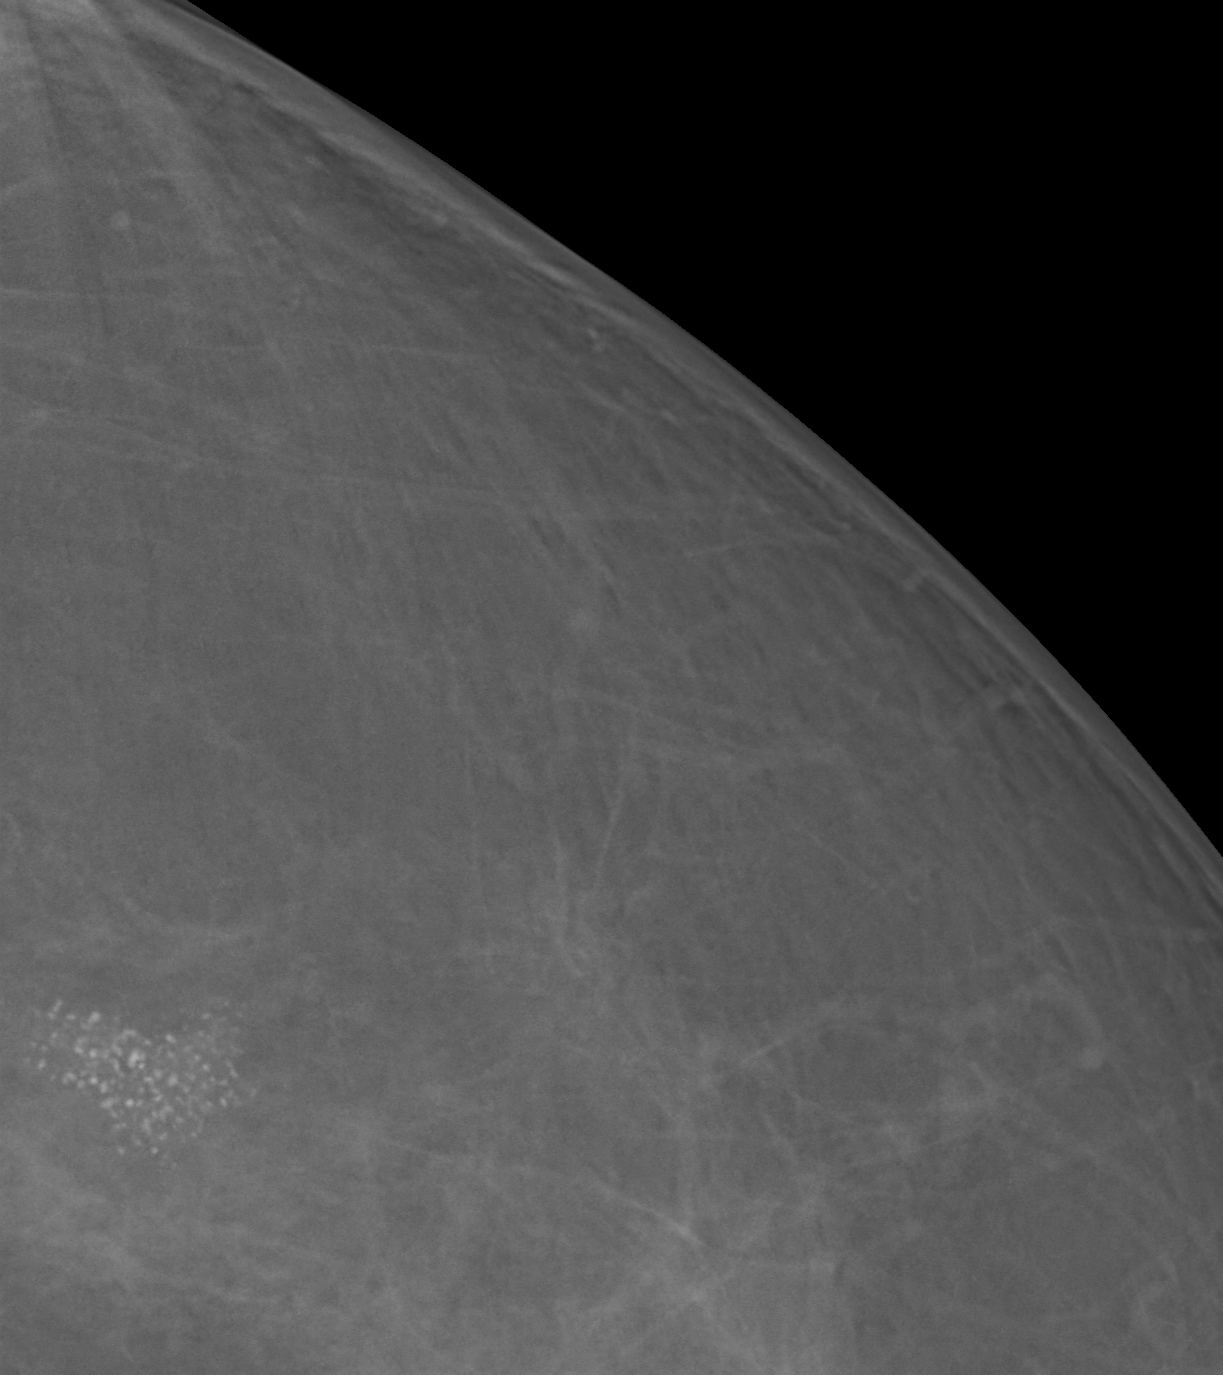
Close-up crop from a mammogram.
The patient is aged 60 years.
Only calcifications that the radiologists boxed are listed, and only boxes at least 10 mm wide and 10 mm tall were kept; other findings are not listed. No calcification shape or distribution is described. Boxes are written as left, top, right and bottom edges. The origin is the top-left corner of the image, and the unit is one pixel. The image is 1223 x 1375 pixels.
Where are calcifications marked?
The radiologists marked microcalcifications: {"left": 19, "top": 987, "right": 288, "bottom": 1188}.